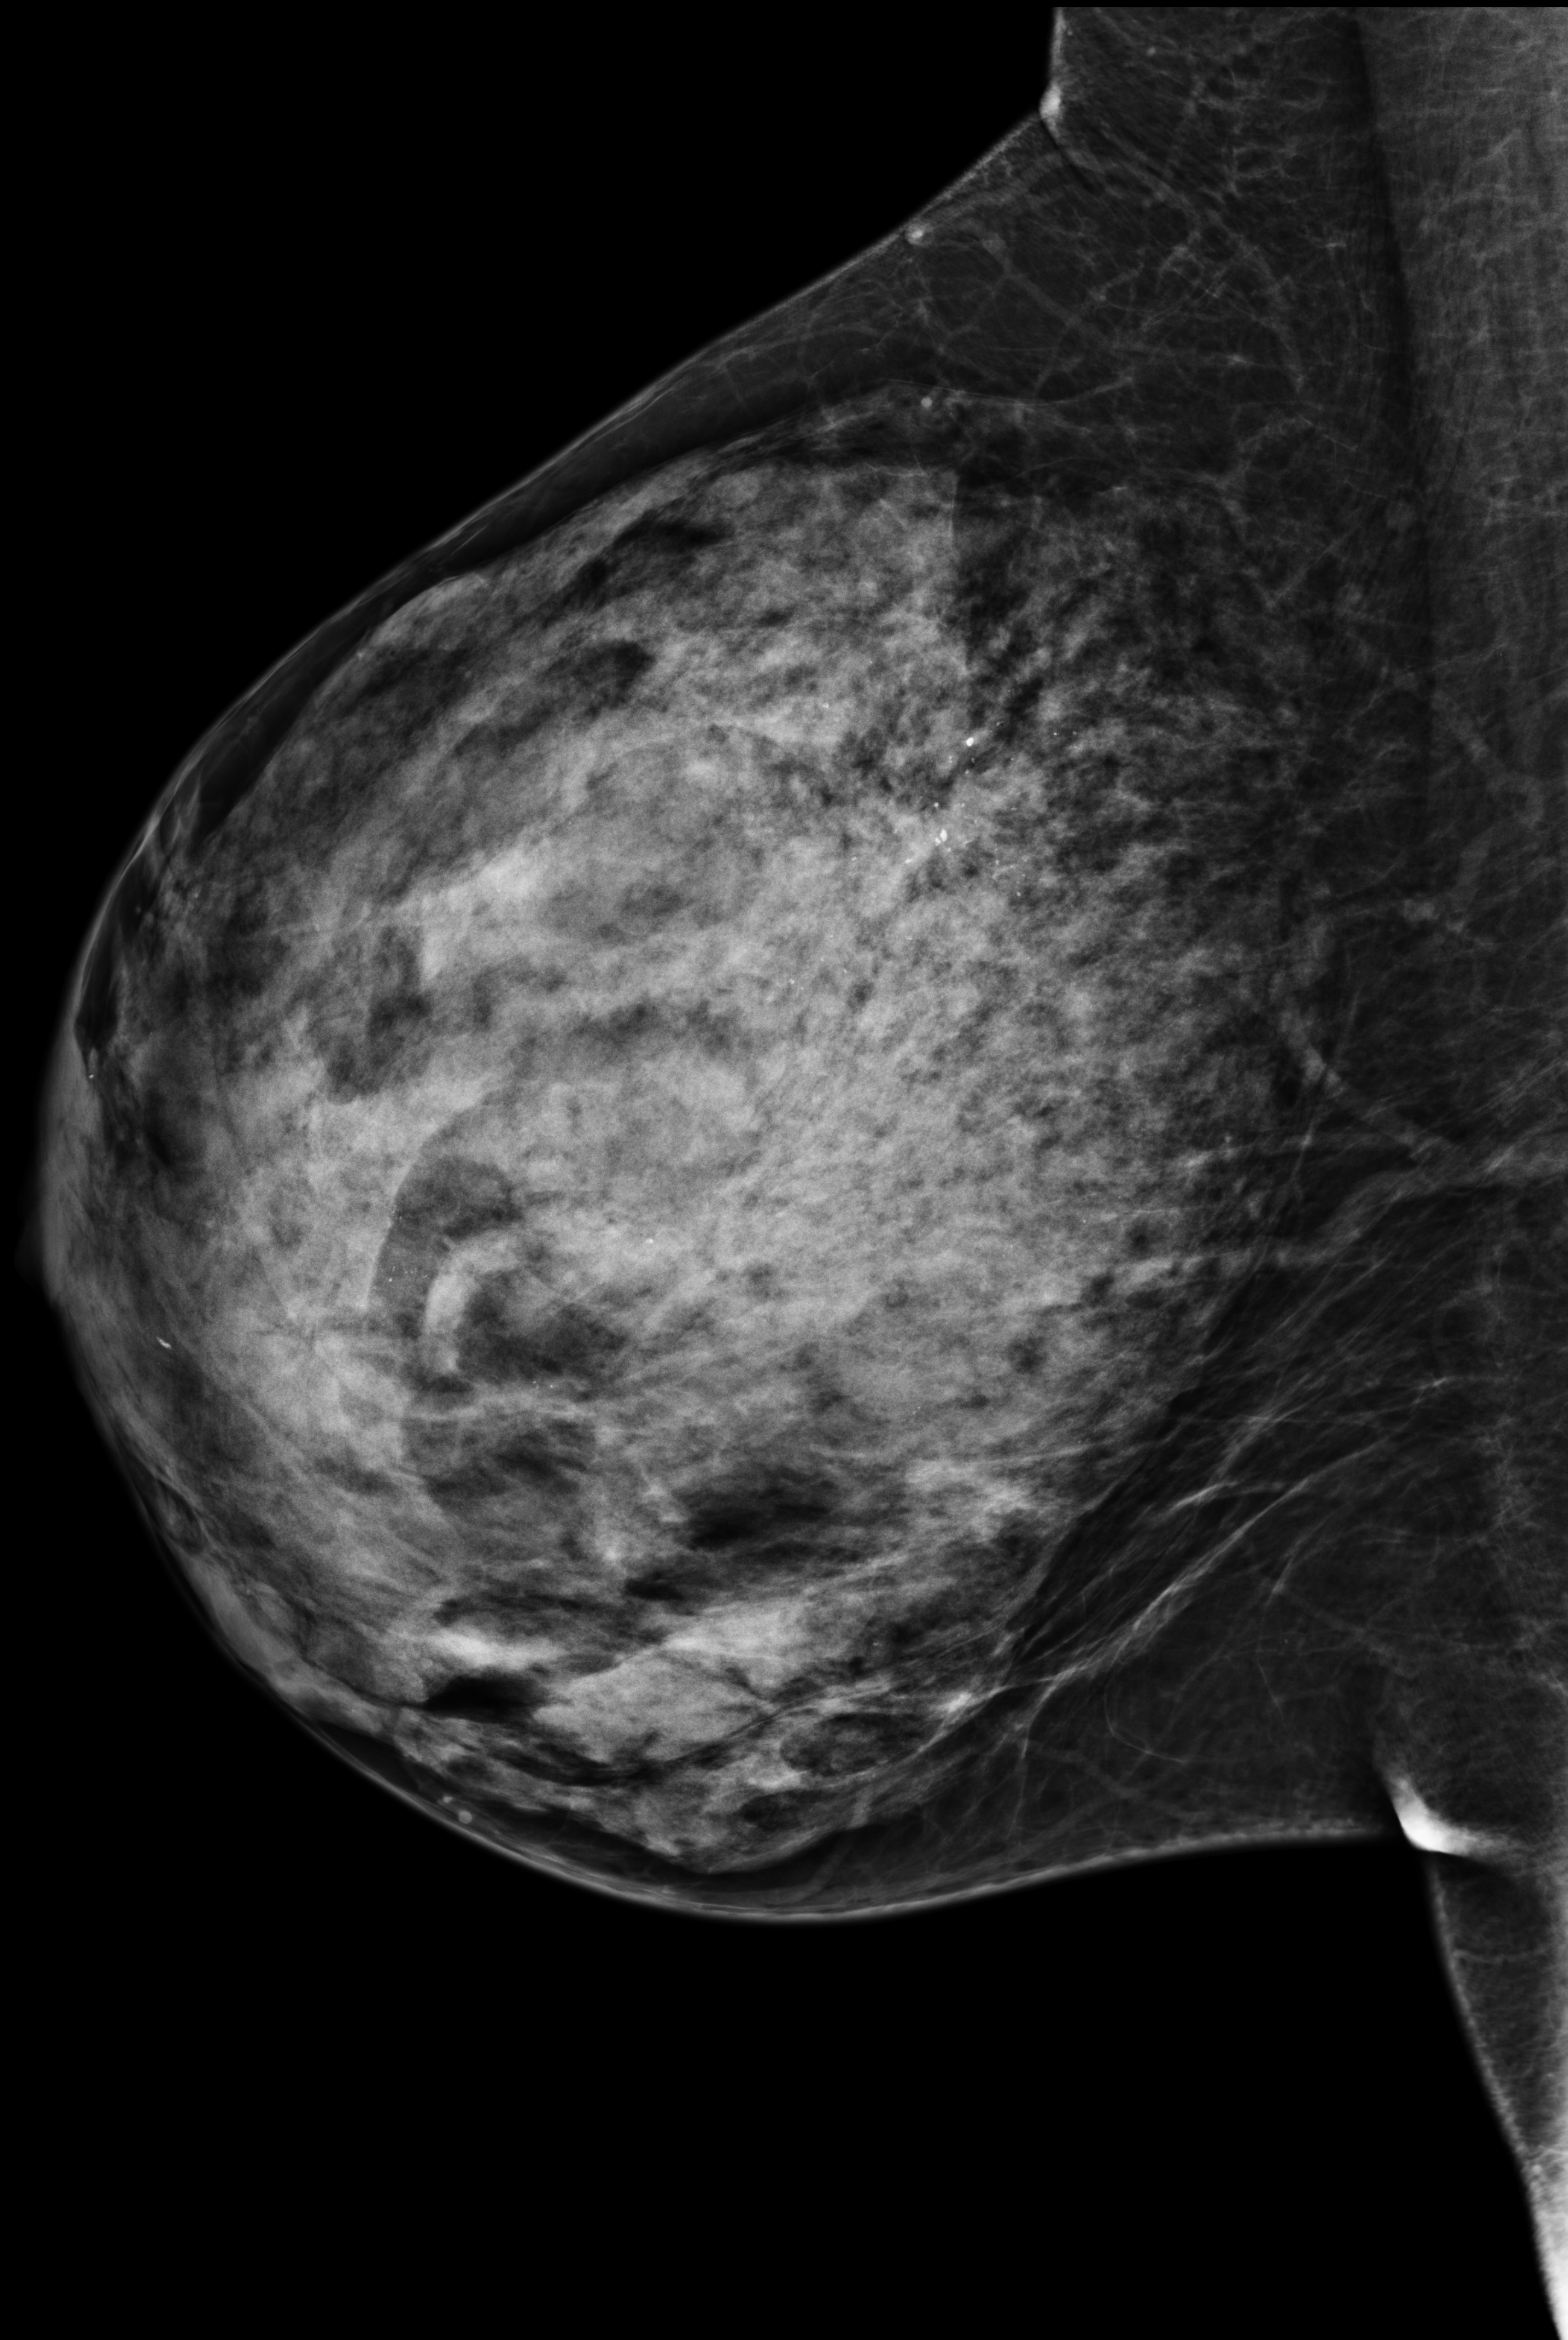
Digital mammography, right breast, mediolateral oblique projection.
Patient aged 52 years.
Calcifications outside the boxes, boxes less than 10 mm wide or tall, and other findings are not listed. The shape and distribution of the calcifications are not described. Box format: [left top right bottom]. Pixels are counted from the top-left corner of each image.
In image 1, one box marks microcalcifications, at [782 677 1113 962].
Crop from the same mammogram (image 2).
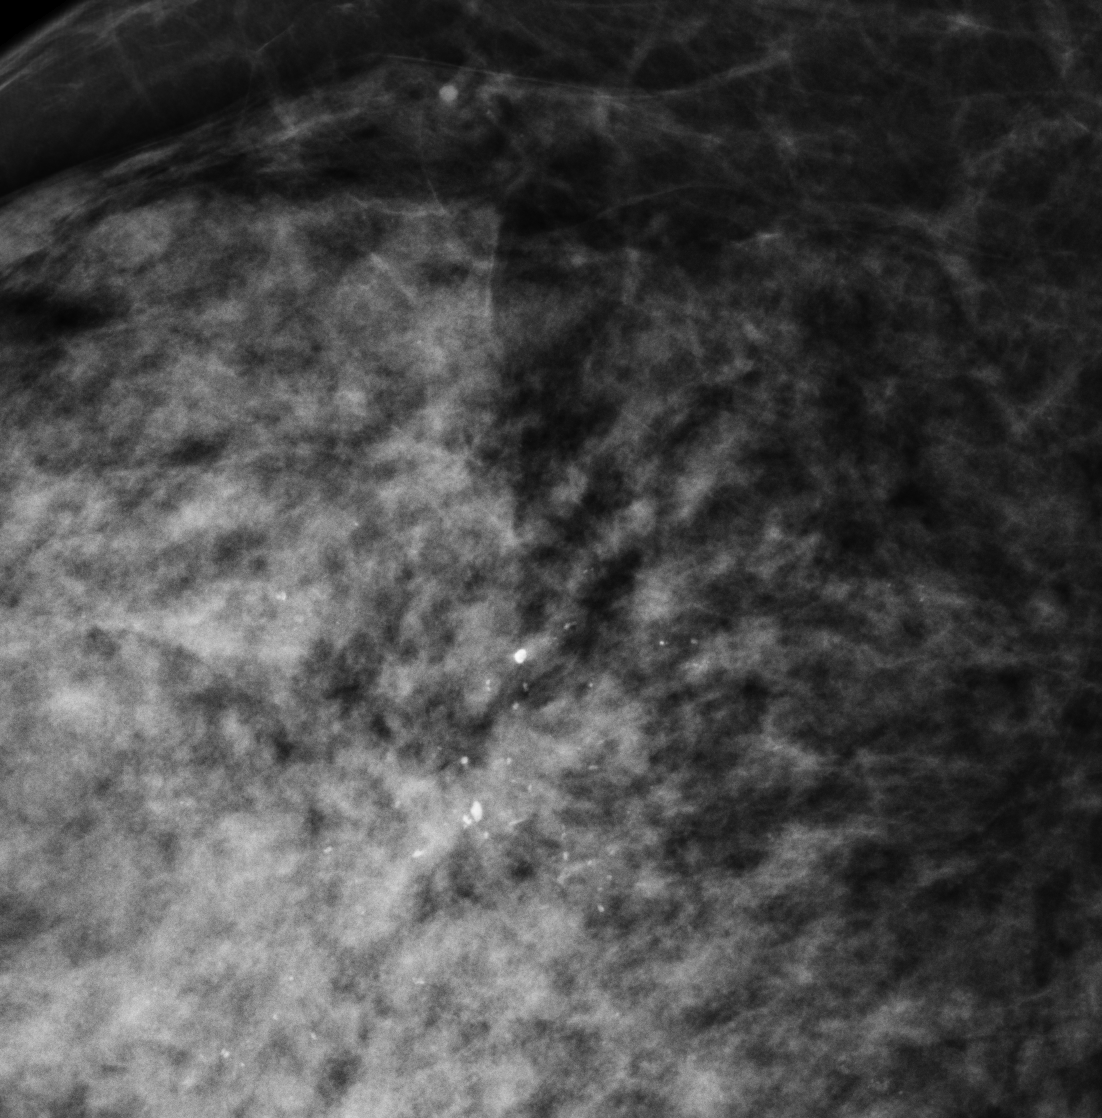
In image 2, the box around the marked calcifications lies at [208 549 757 1021].